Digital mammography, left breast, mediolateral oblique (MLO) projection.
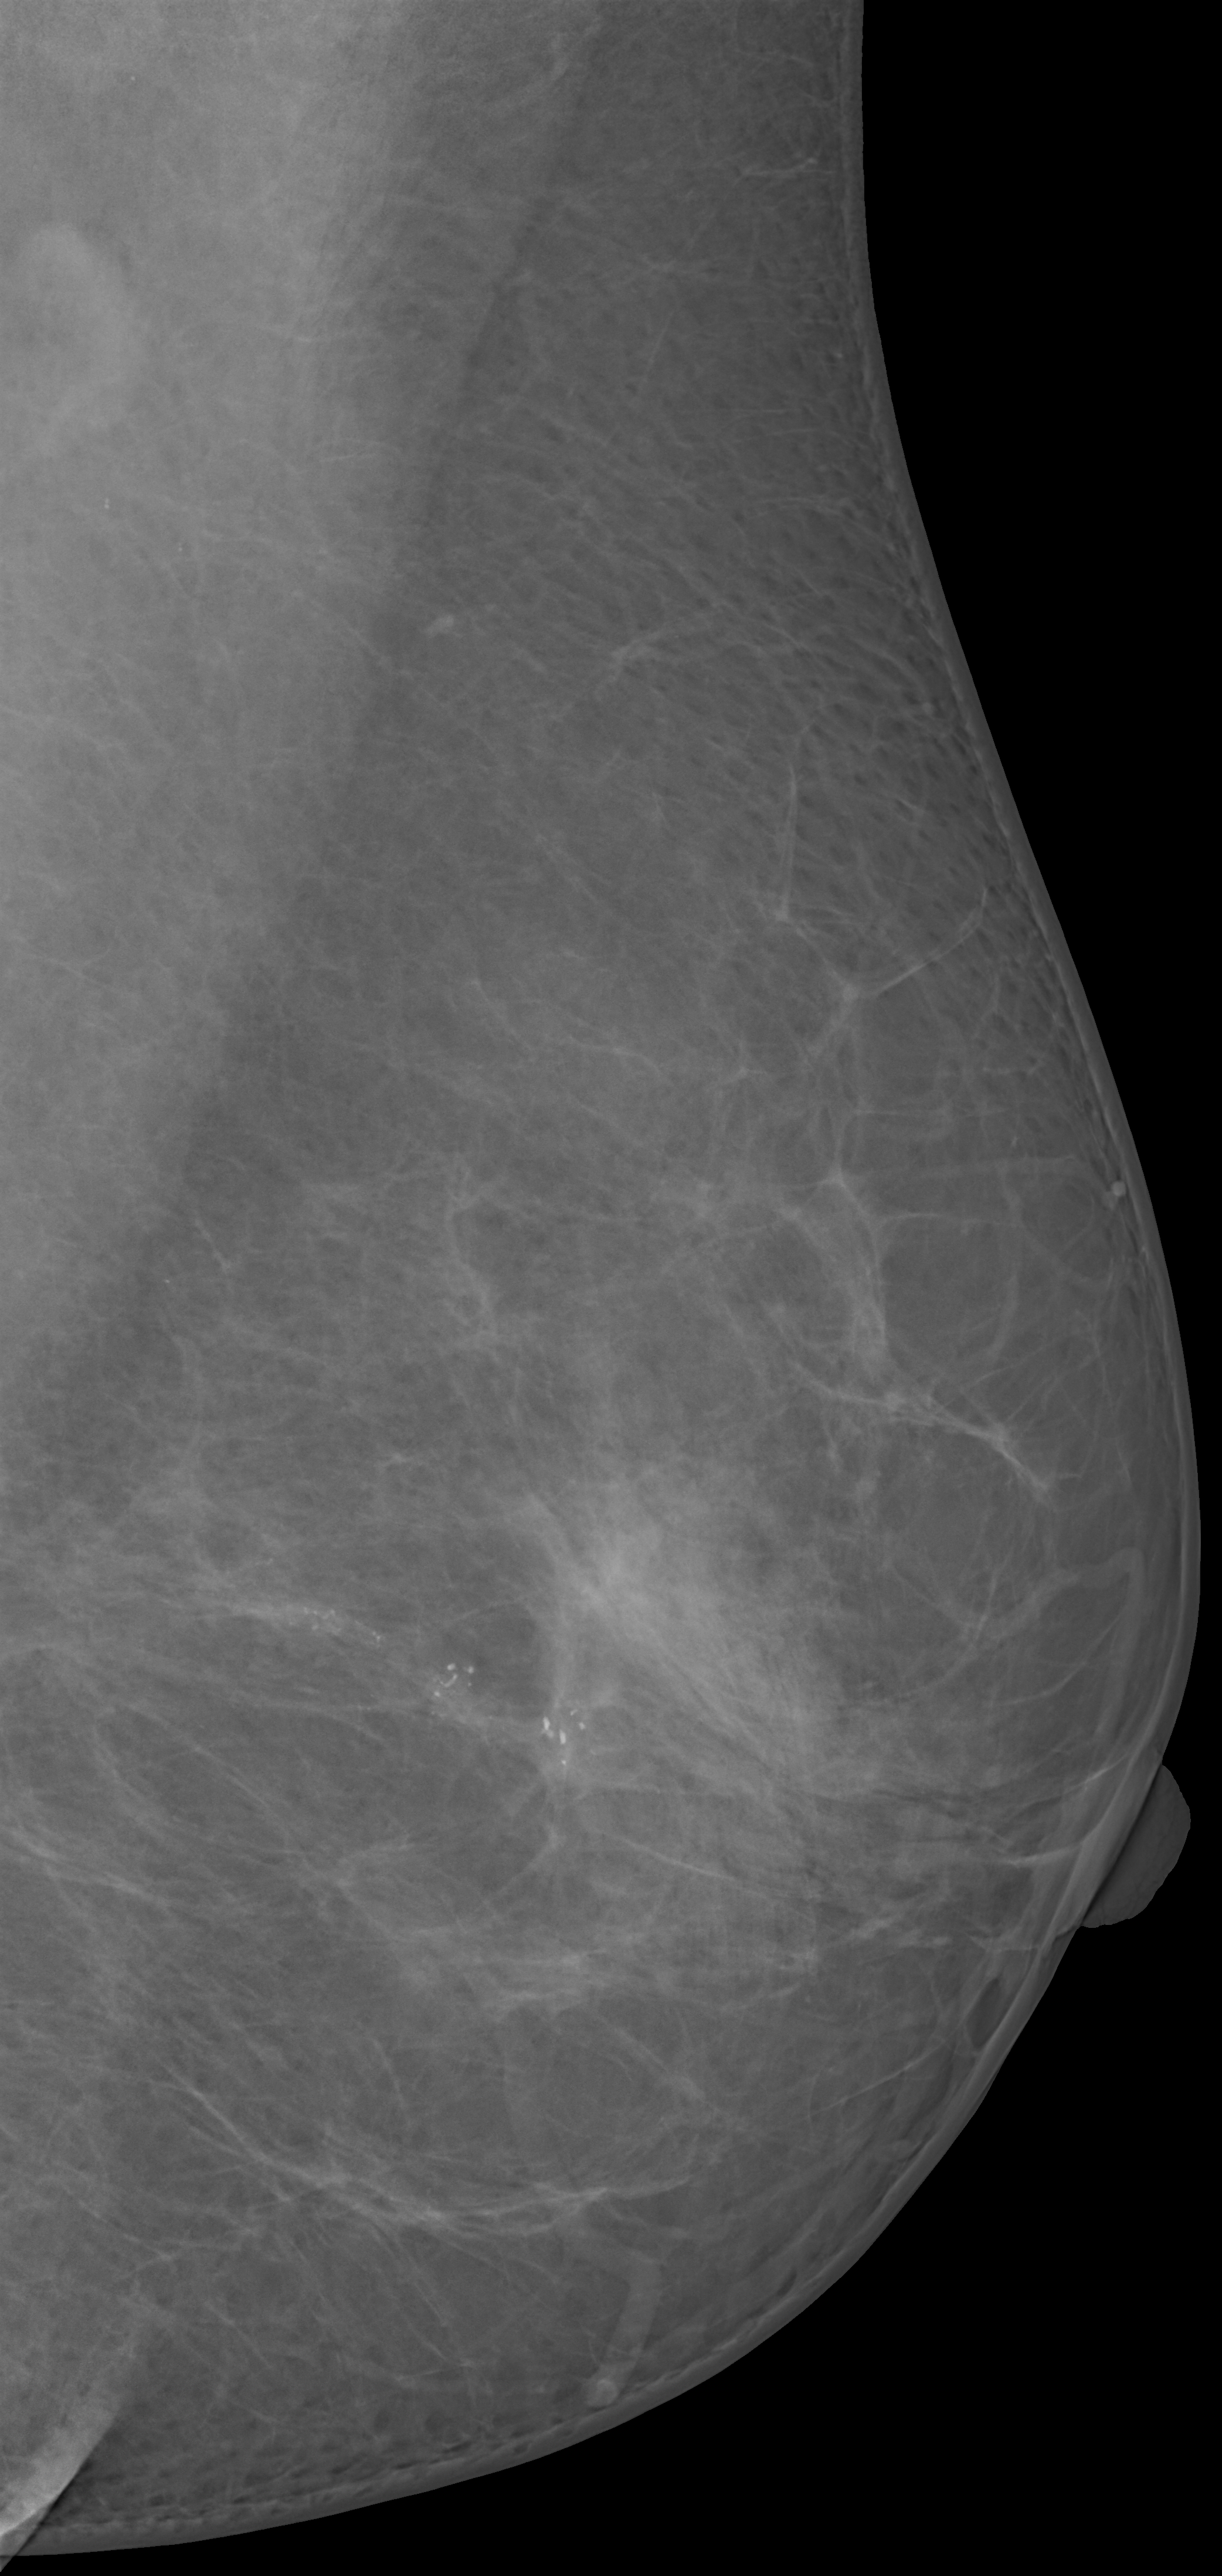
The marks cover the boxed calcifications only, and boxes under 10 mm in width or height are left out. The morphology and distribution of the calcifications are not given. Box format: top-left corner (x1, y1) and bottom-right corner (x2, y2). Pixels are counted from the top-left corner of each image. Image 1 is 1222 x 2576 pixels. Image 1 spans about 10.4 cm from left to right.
{"image": 1, "finding": "calcifications", "boxes": [{"x1": 246, "y1": 1592, "x2": 609, "y2": 1798}], "box_sizes": ["31 x 18 mm"]}
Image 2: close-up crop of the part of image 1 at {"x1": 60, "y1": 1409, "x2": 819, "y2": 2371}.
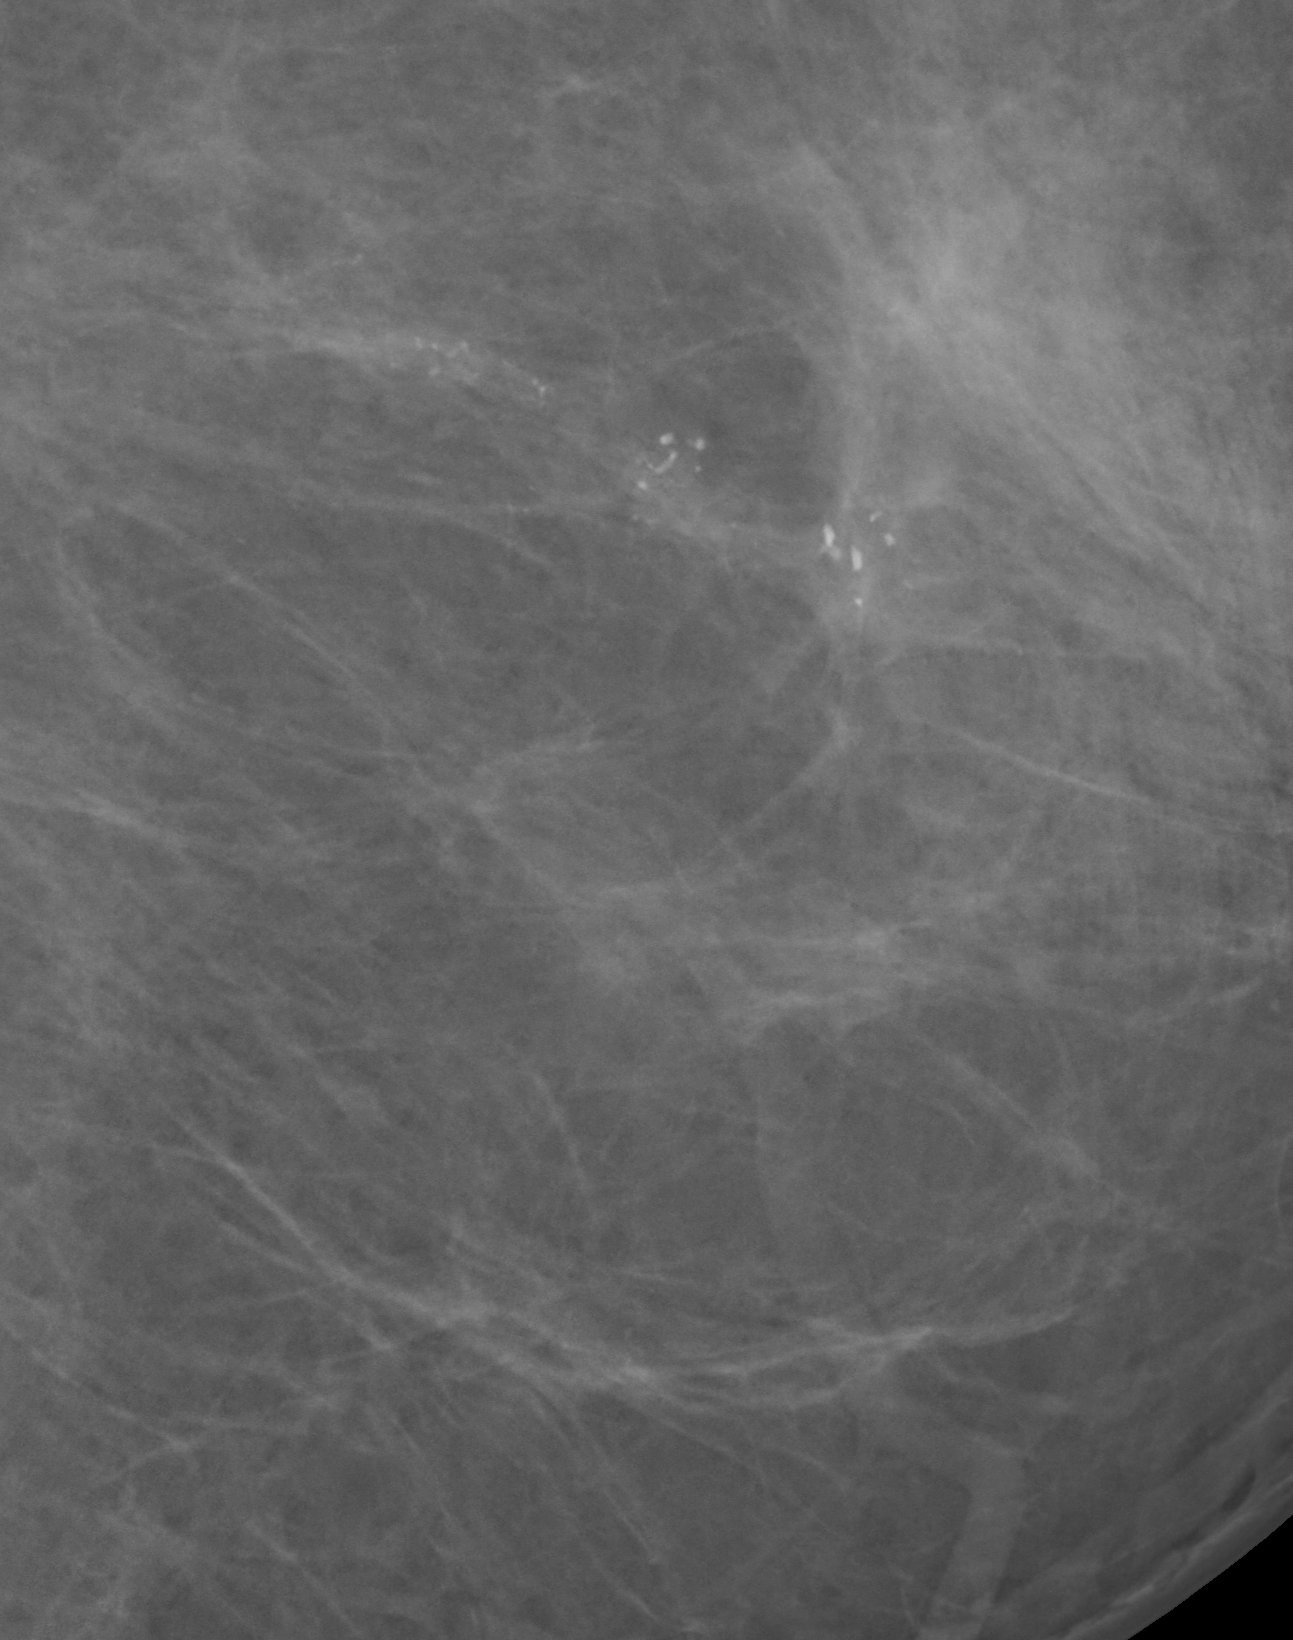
{"image": 2, "finding": "calcifications", "boxes": [{"x1": 317, "y1": 312, "x2": 936, "y2": 662}]}